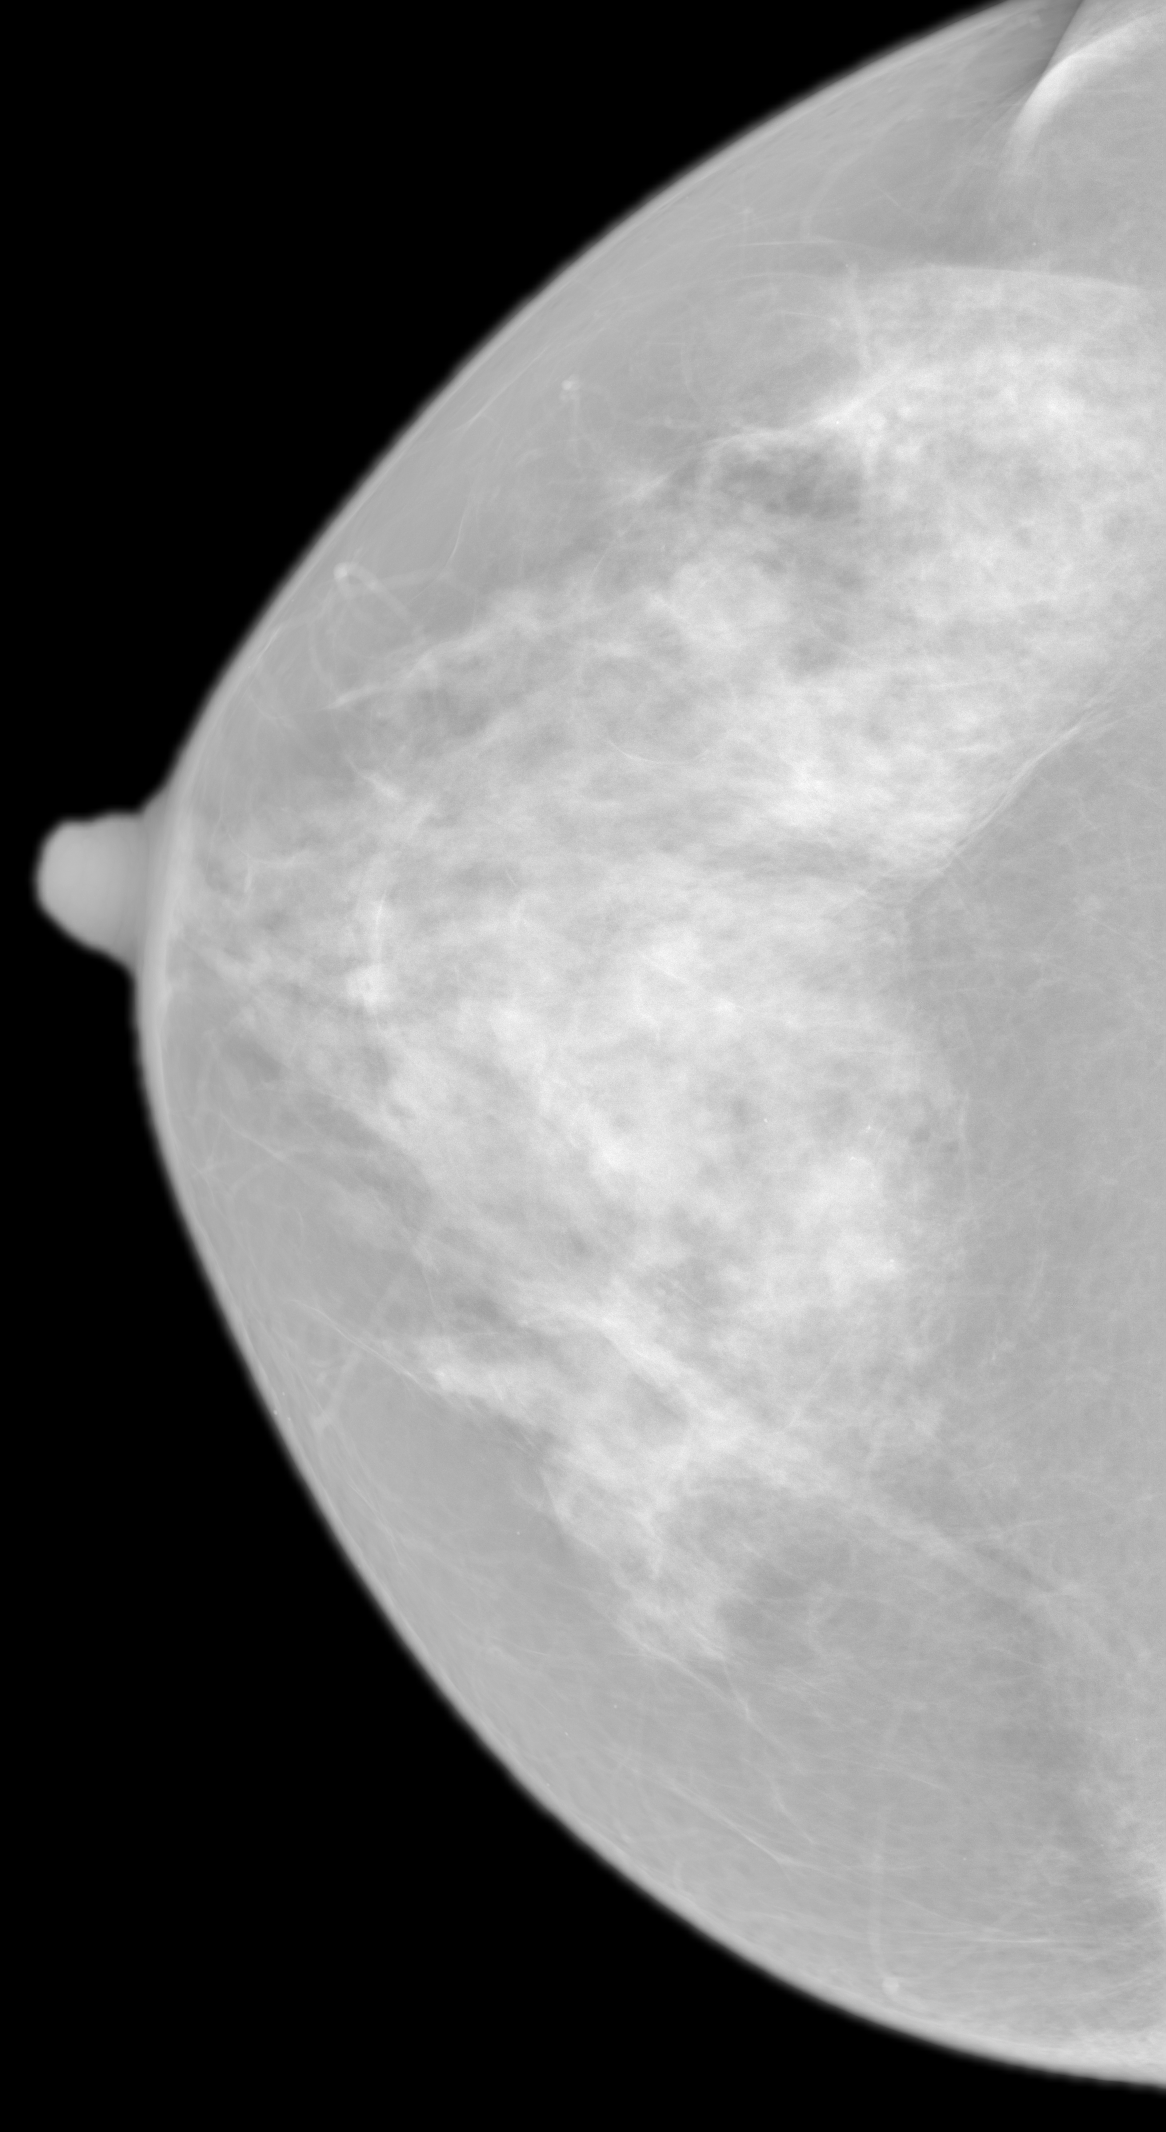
Mammogram of the right breast, CC view.
Acquired on a GE unit.
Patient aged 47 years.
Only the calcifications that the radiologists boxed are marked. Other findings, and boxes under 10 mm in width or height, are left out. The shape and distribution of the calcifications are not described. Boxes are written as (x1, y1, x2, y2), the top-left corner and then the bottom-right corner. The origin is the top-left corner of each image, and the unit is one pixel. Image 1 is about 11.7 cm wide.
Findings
In image 1, one box marks calcifications, at (816, 1080, 962, 1294).
The box measures about 15 x 21 mm (width x height).
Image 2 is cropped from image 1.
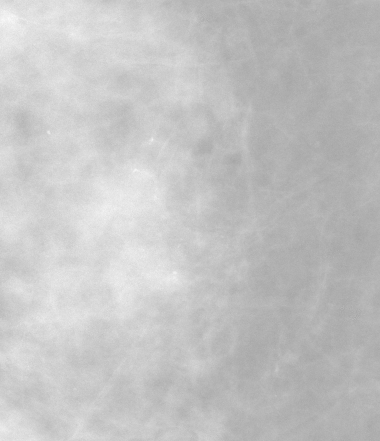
Marked in image 2: calcifications, at (99, 92, 245, 306).